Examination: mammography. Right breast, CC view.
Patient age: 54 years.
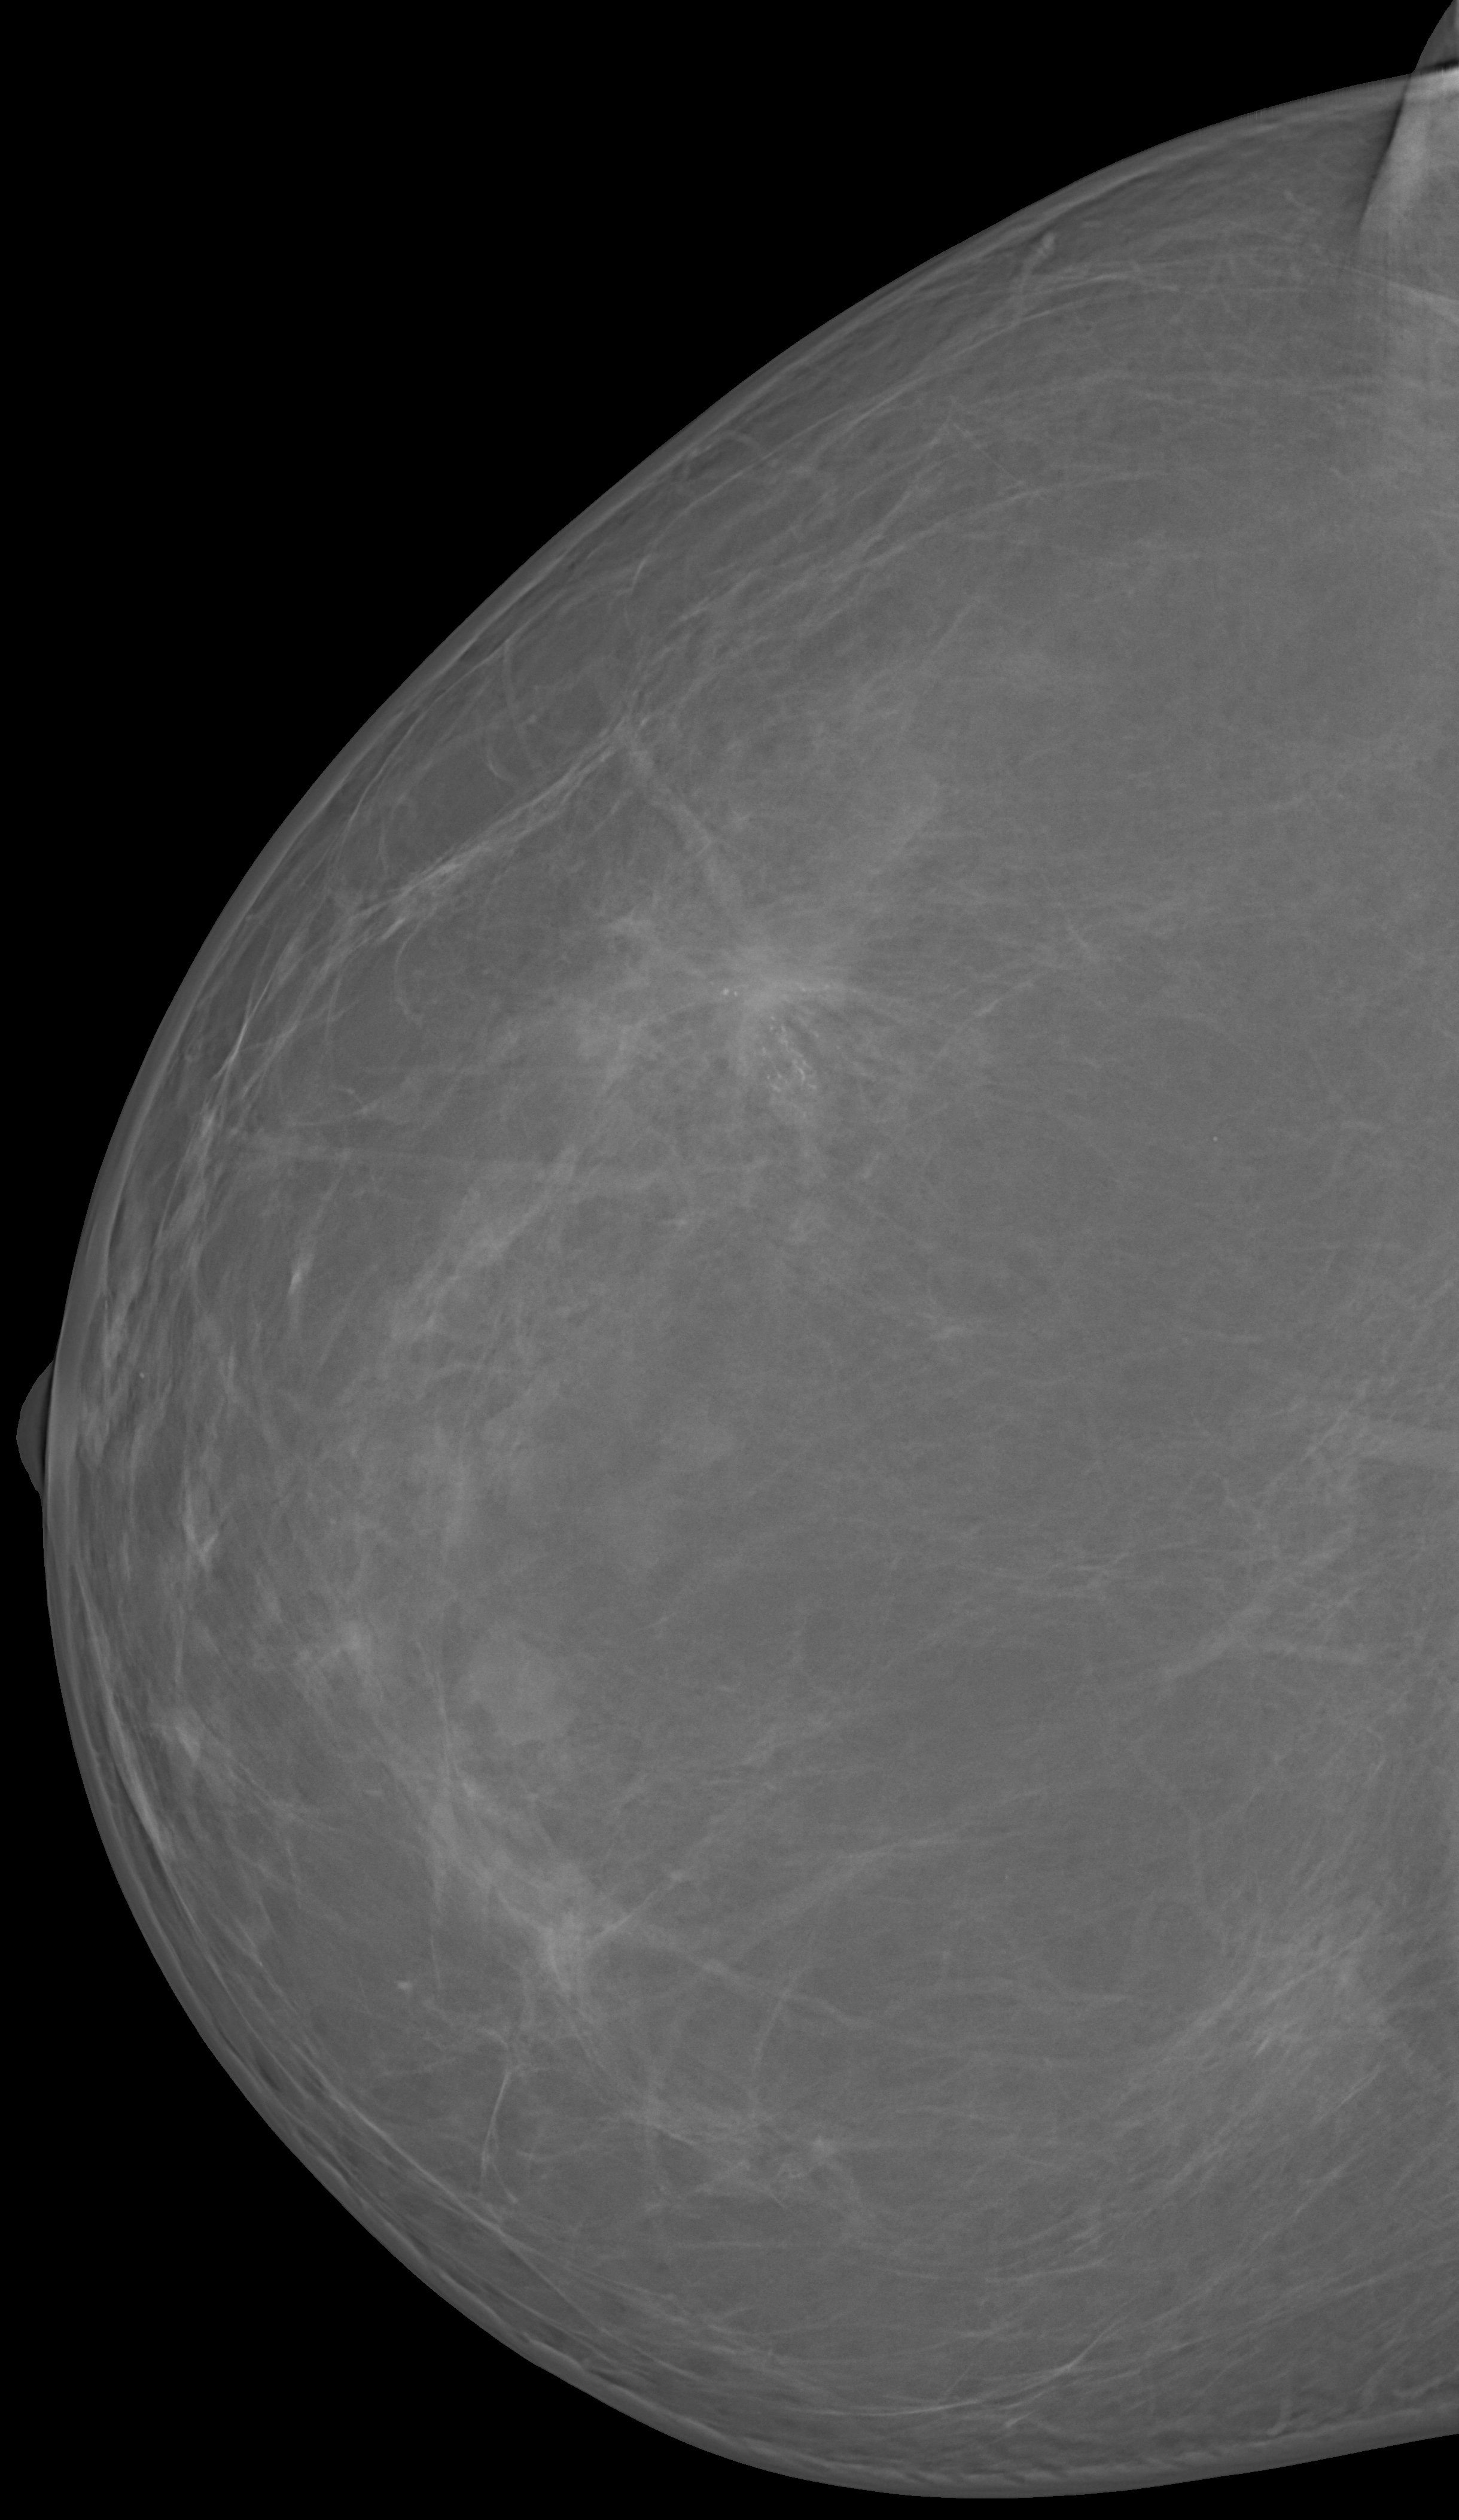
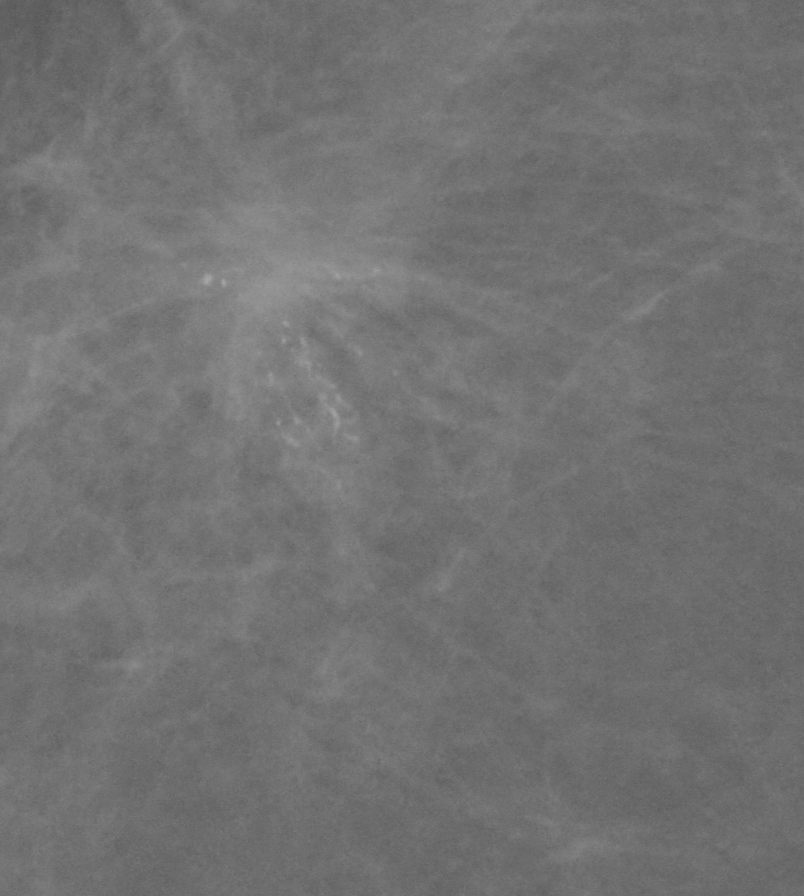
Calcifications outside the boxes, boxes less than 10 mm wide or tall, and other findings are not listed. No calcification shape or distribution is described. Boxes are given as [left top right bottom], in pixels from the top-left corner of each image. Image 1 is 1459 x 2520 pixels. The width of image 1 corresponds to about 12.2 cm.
Marked microcalcifications in image 1: [718 975 860 1131]
Box size (width x height): about 12 x 13 mm
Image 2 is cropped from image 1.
Marked microcalcifications in image 2: [195 251 432 513]